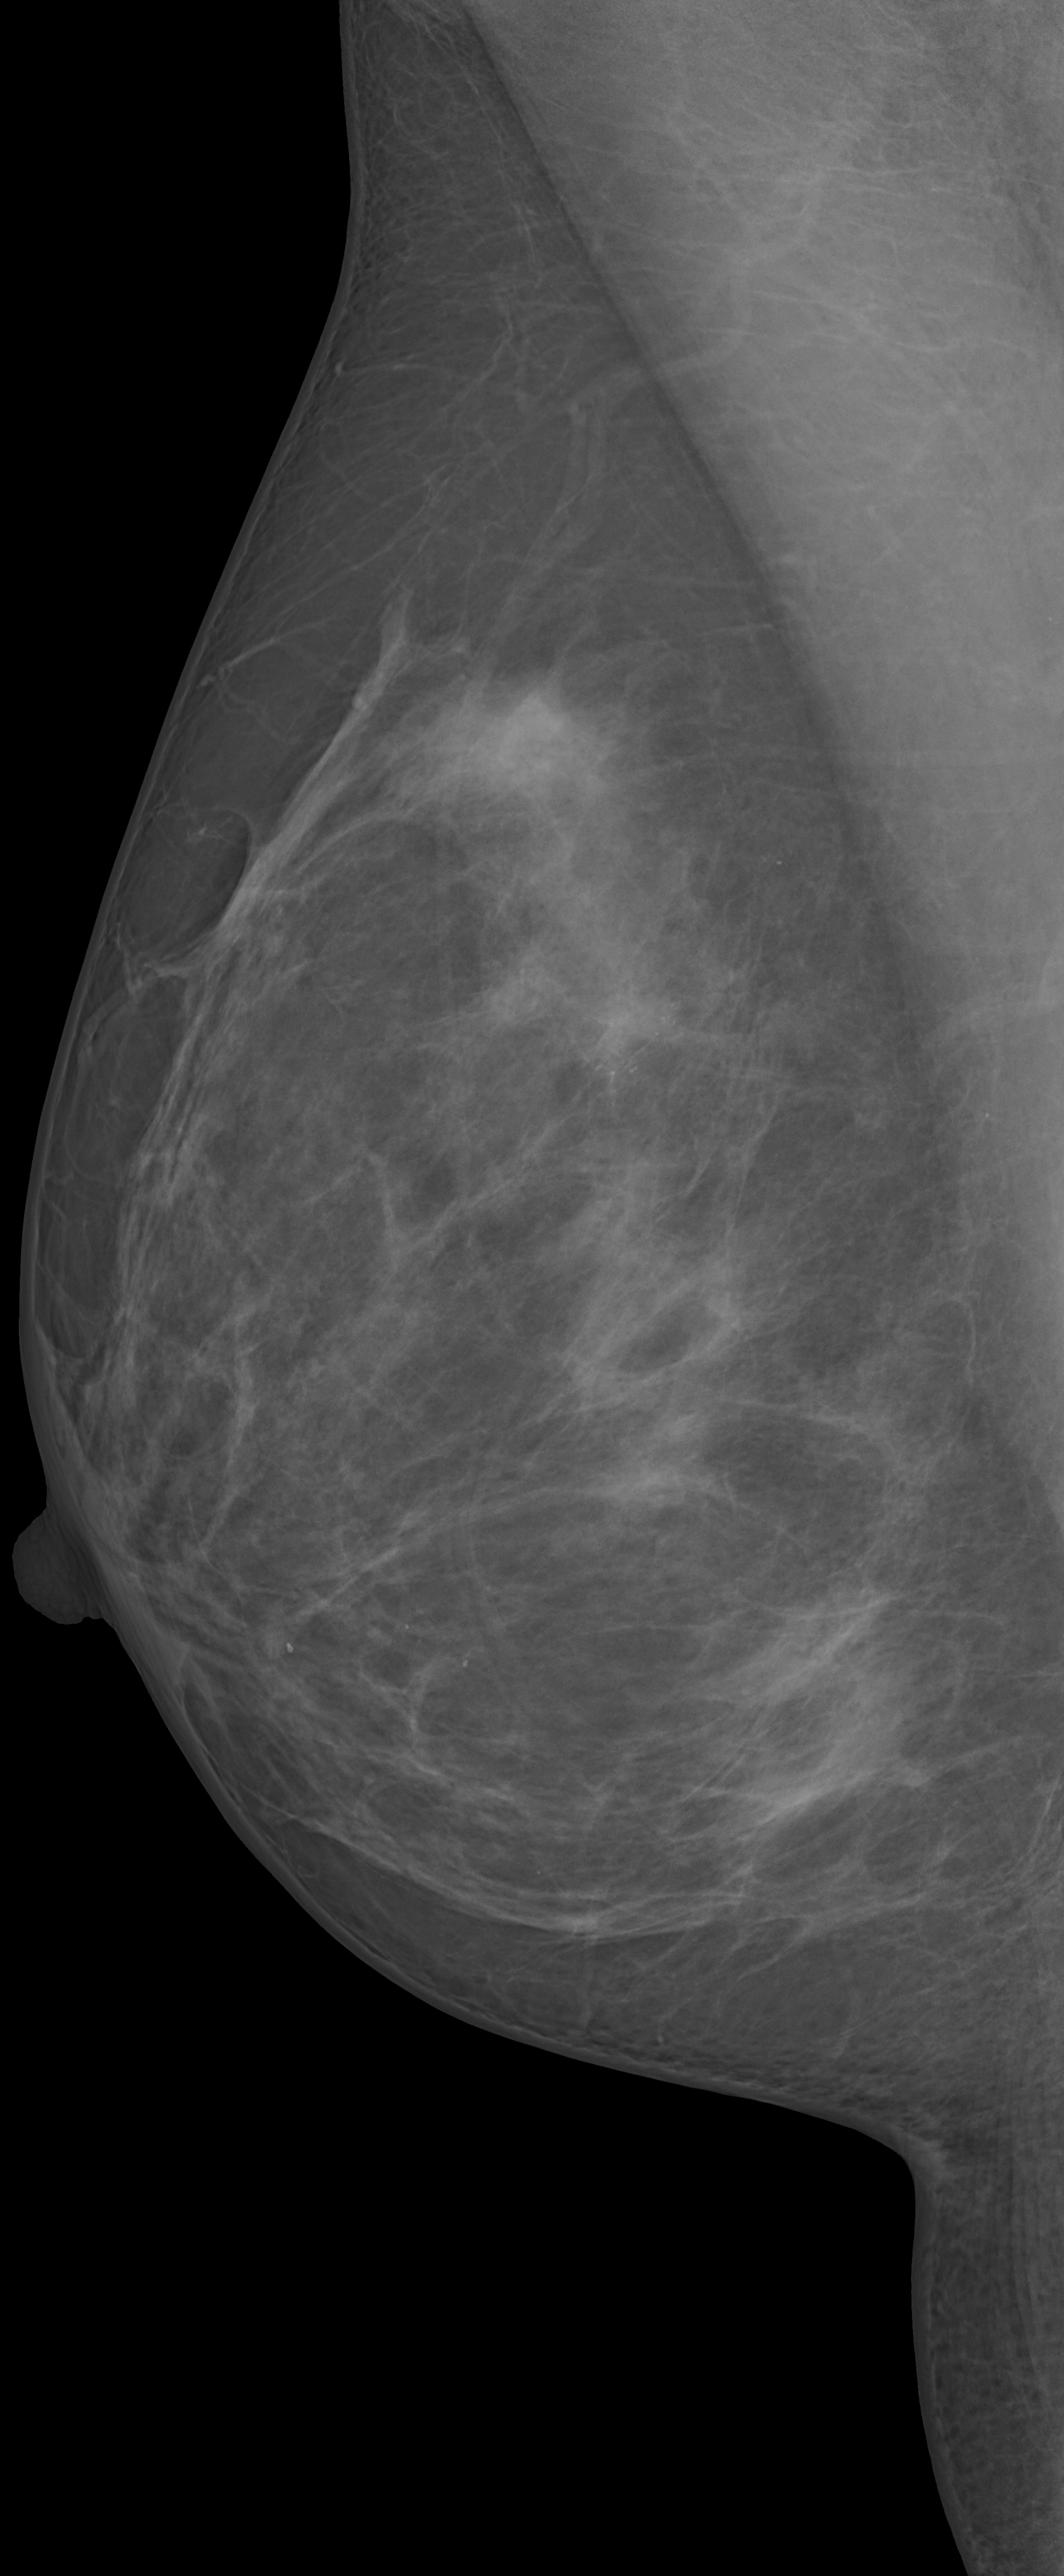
This is the mediolateral oblique view of the right breast.
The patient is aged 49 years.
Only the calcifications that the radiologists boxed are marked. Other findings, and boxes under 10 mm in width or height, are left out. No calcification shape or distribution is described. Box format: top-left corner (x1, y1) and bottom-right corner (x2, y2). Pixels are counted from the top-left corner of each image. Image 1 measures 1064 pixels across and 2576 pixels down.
{"image": 1, "finding": "calcifications", "boxes": [{"x1": 593, "y1": 989, "x2": 697, "y2": 1111}]}
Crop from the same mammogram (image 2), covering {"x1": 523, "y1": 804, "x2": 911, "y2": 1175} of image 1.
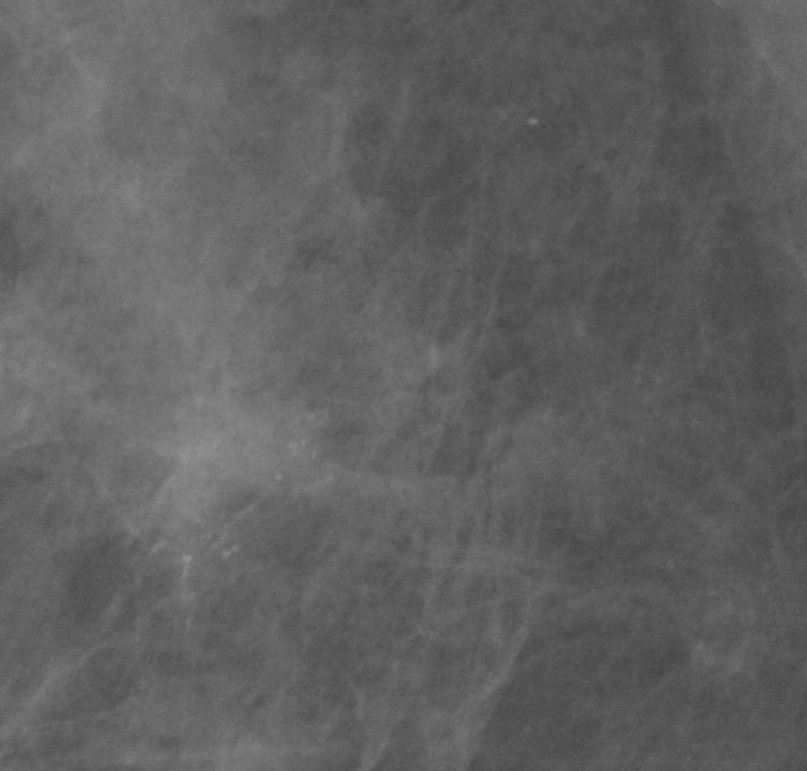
{"image": 2, "finding": "calcifications", "boxes": [{"x1": 146, "y1": 383, "x2": 362, "y2": 637}]}